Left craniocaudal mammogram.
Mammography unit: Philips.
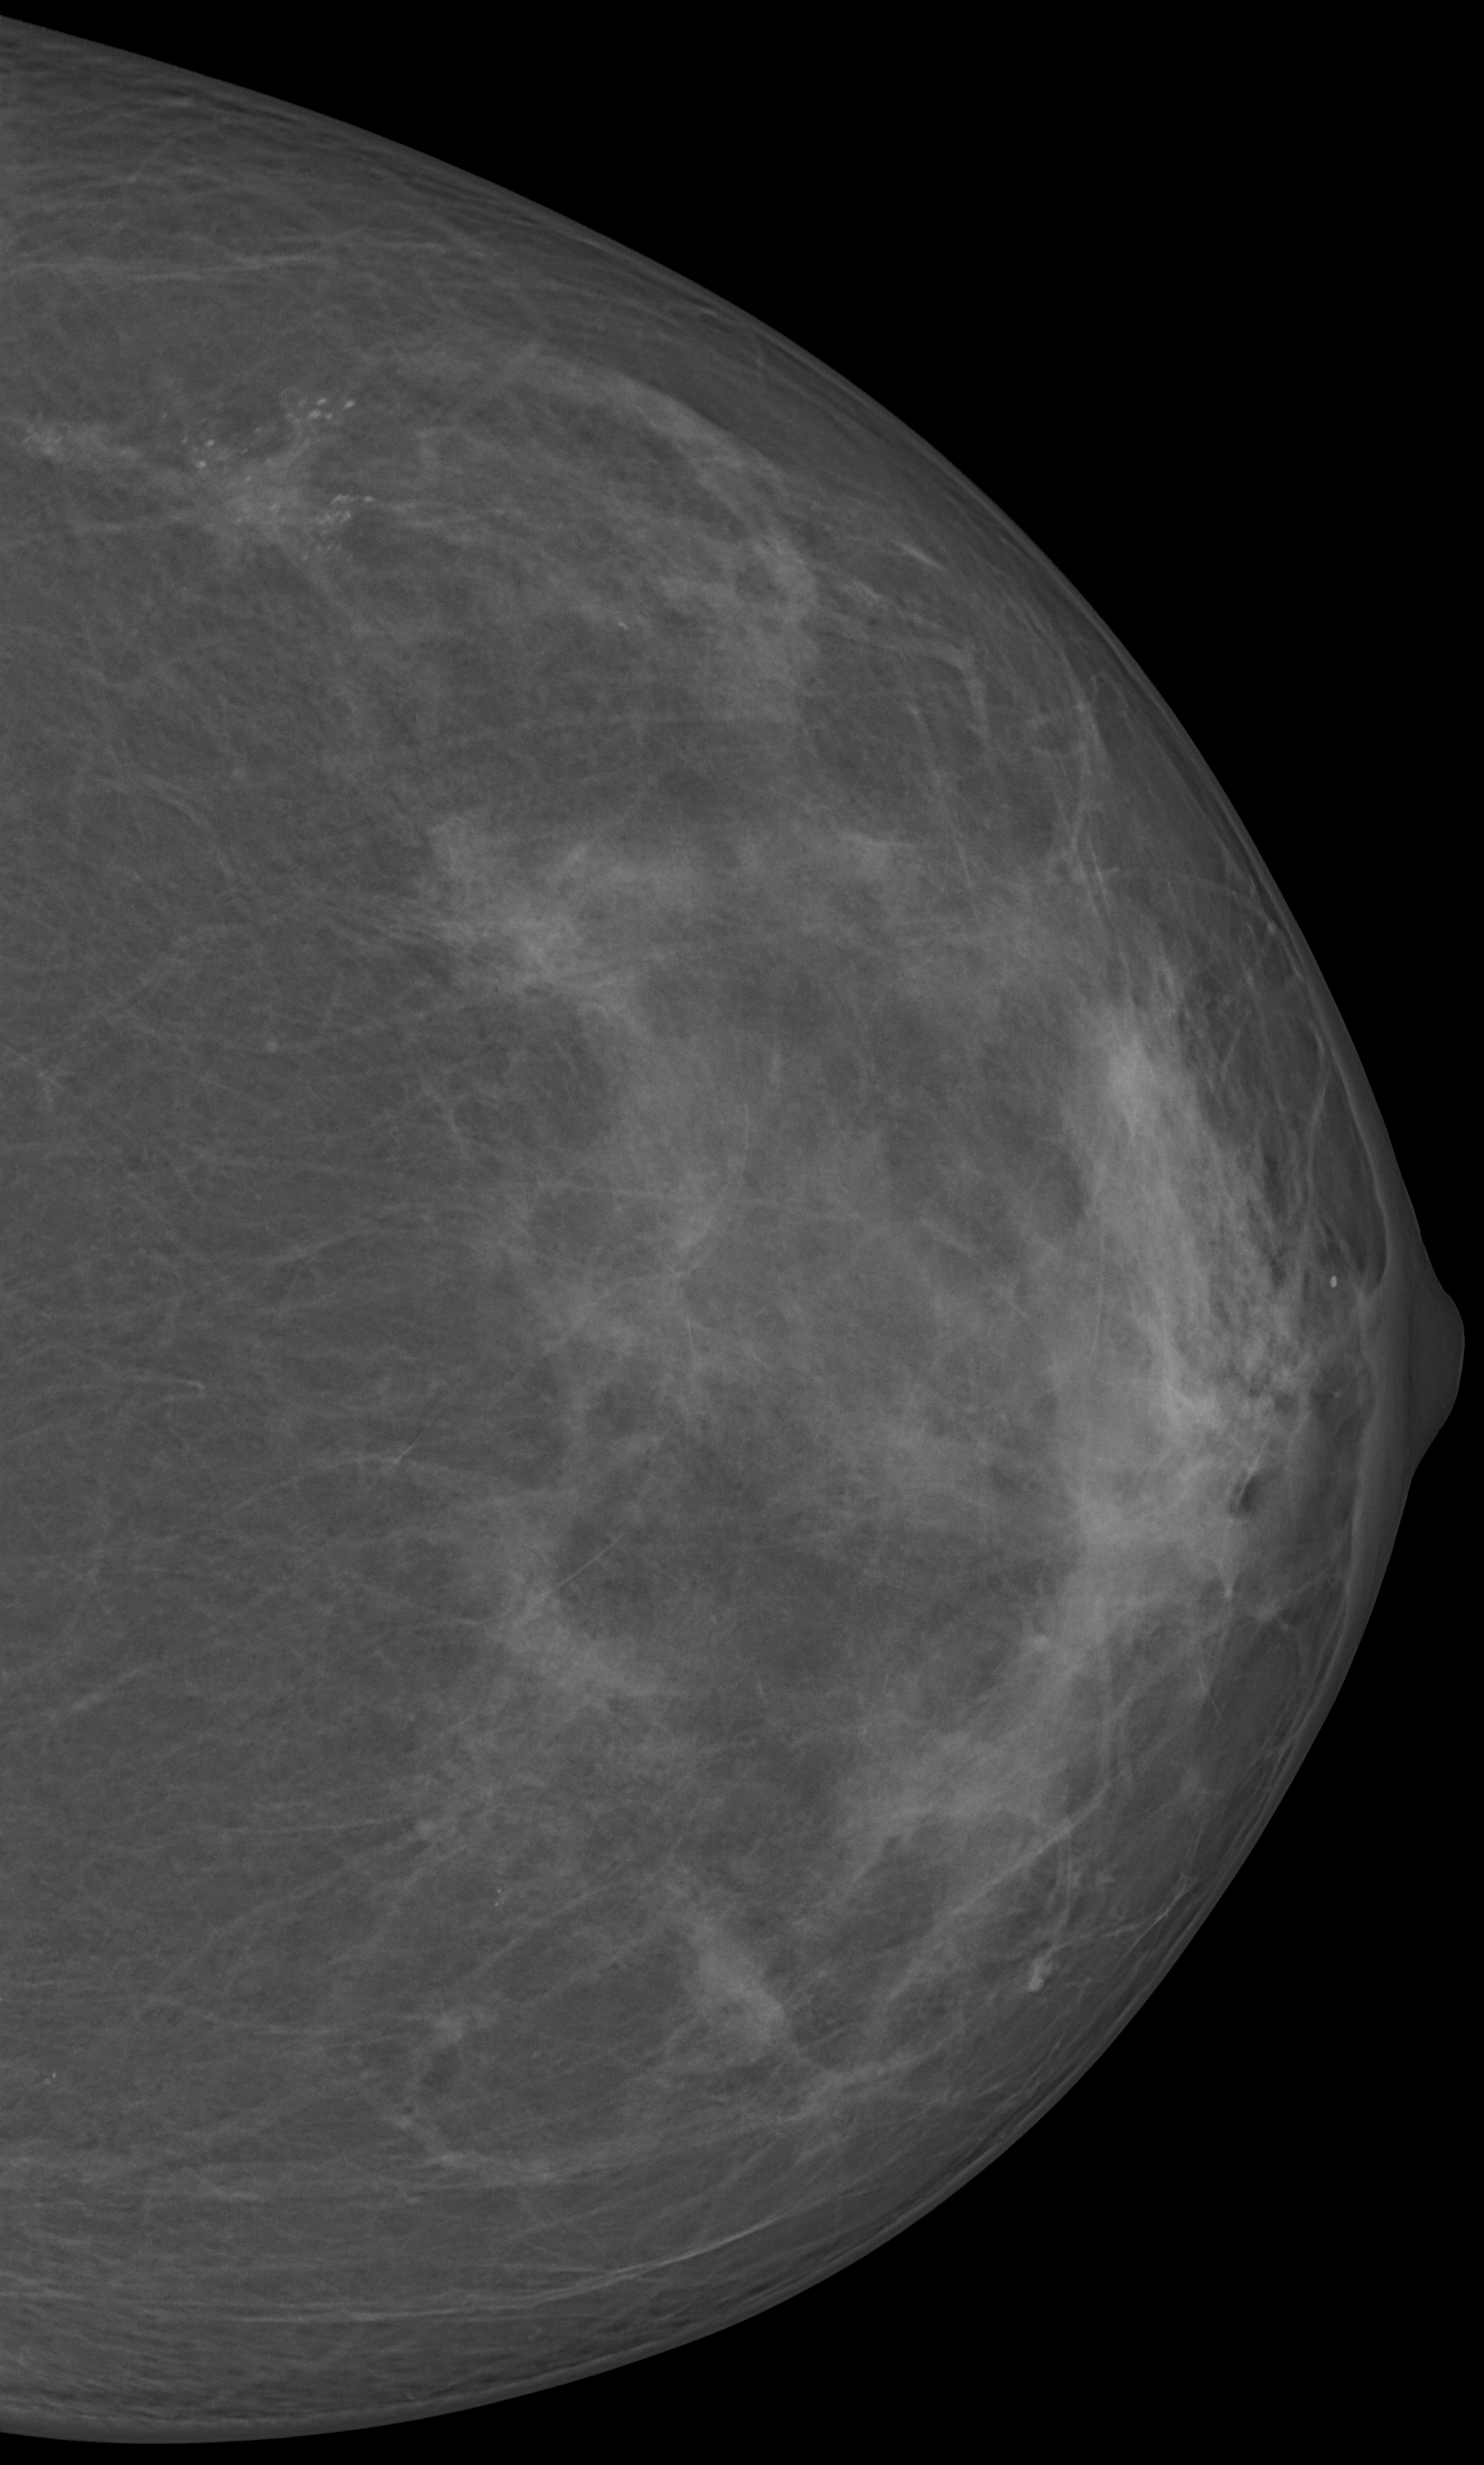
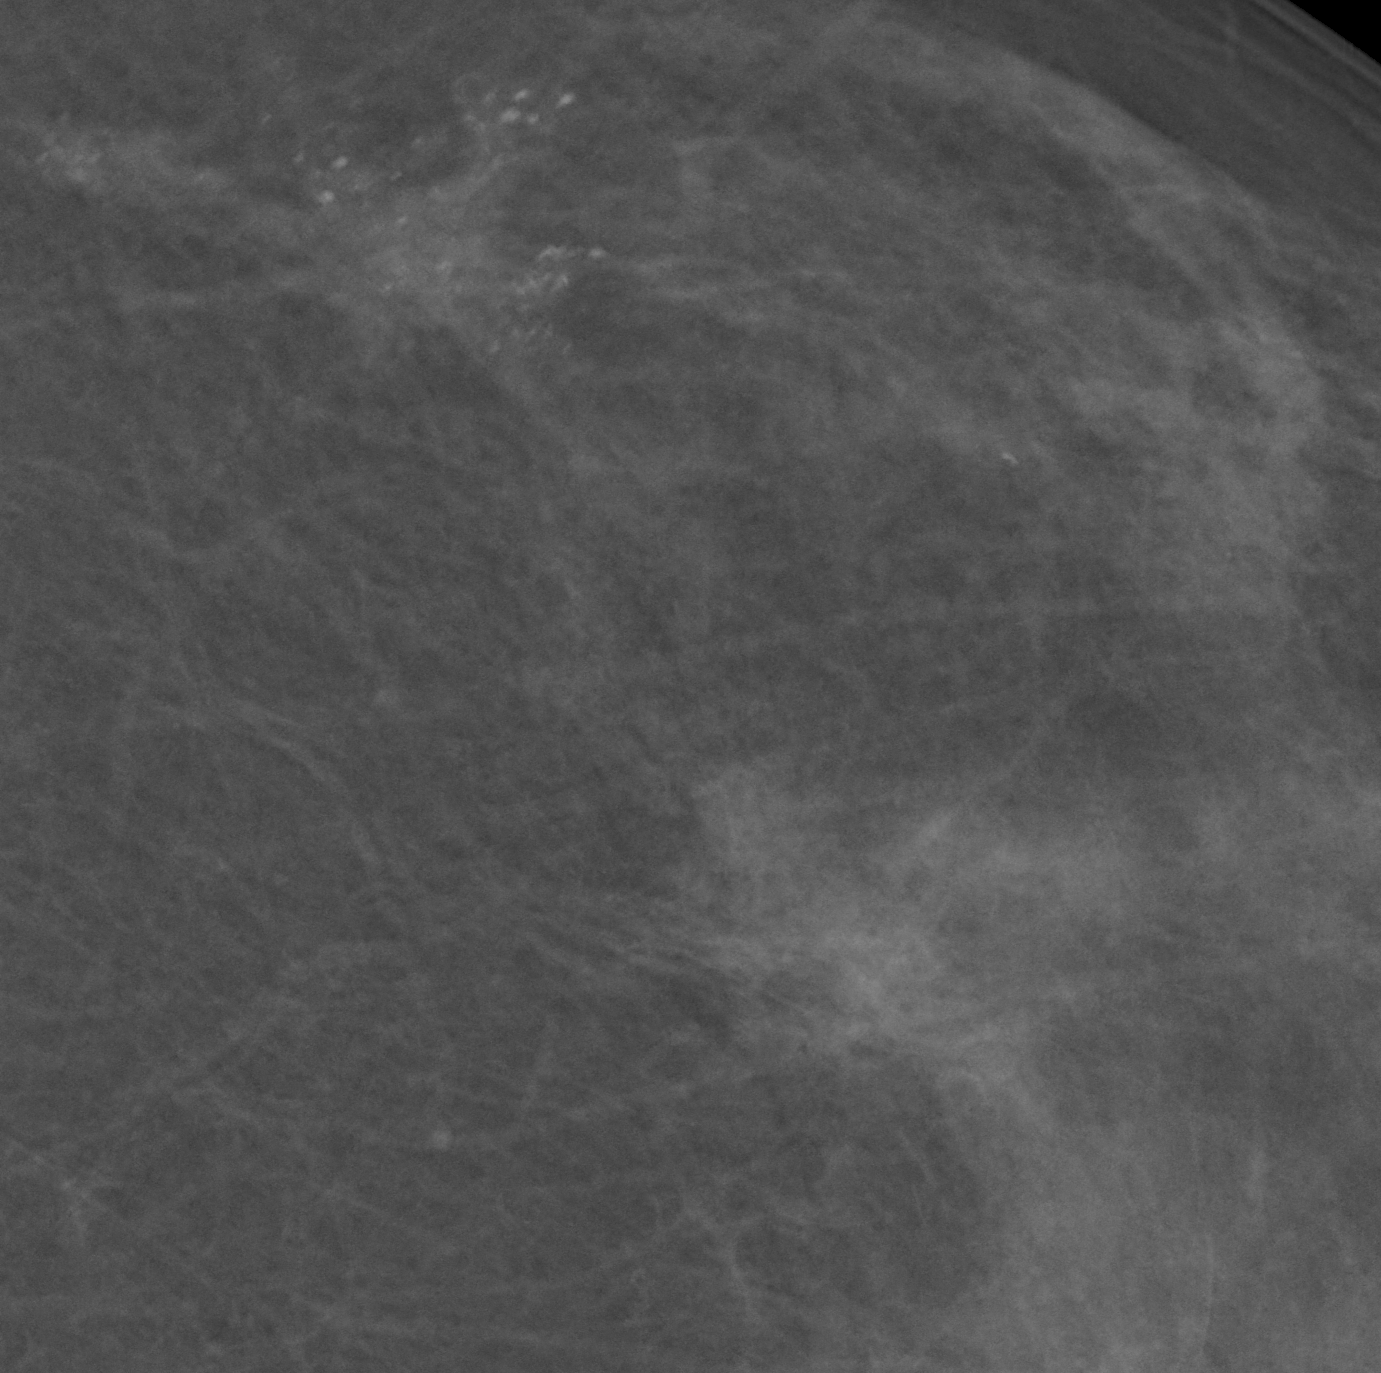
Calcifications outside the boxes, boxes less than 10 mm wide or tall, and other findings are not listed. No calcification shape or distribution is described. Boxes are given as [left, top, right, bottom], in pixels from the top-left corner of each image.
Marked in image 1: calcifications, at [19, 368, 381, 587].
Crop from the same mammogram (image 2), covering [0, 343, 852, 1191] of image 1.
Calcifications are marked in image 2 (one box): [31, 41, 617, 396].